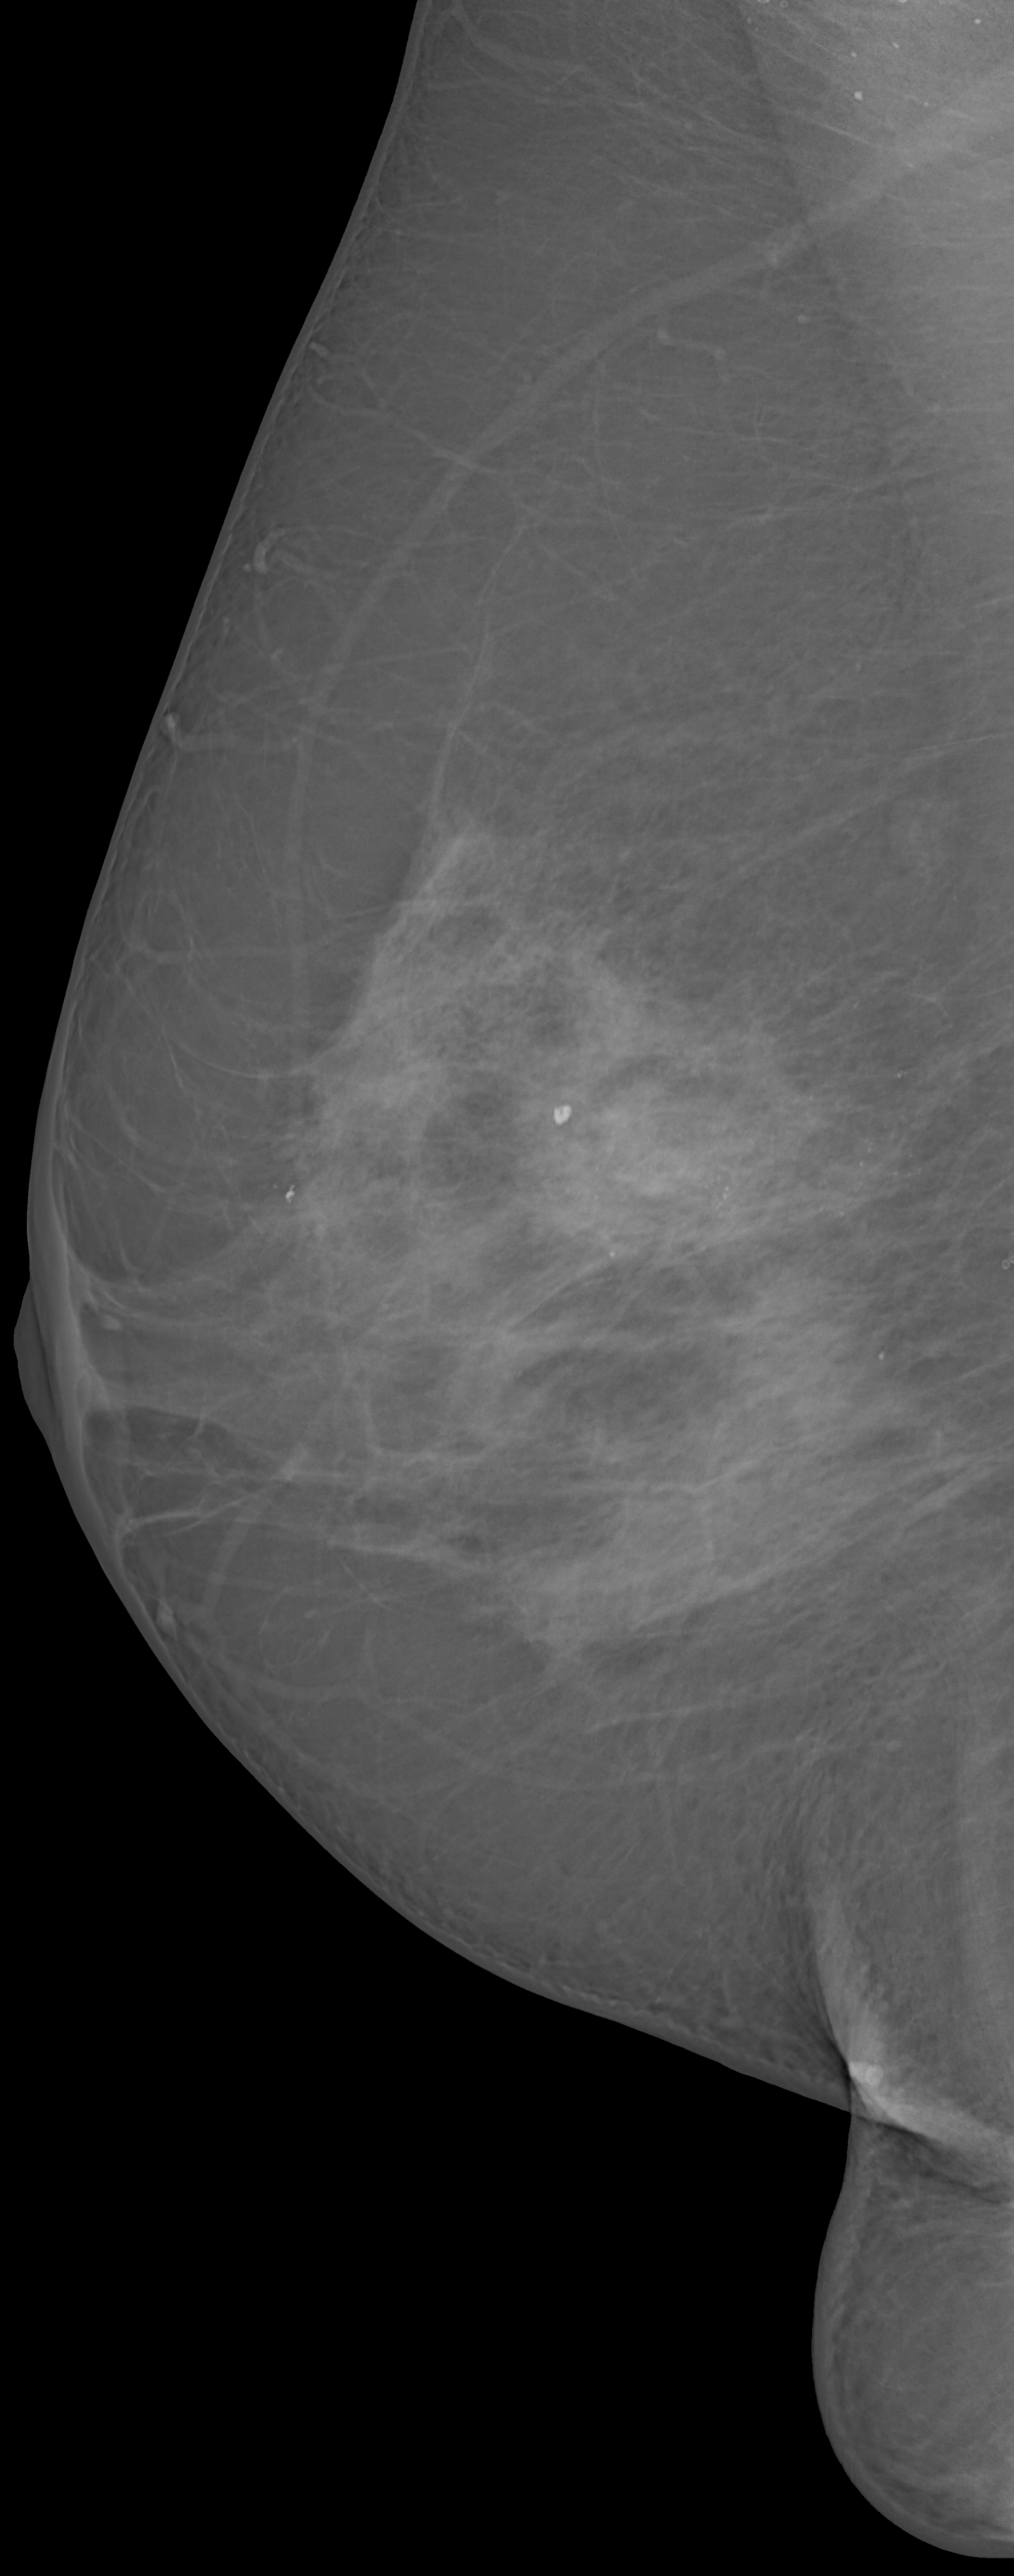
This is the mediolateral oblique (MLO) view of the right breast.
The image comes from a Philips system.
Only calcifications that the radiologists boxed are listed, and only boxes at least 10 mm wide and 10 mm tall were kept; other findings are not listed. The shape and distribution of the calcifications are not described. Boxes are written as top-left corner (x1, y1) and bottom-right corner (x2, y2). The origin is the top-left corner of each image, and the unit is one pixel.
Calcifications are marked in image 1 (one box): {"x1": 598, "y1": 1051, "x2": 959, "y2": 1263}.
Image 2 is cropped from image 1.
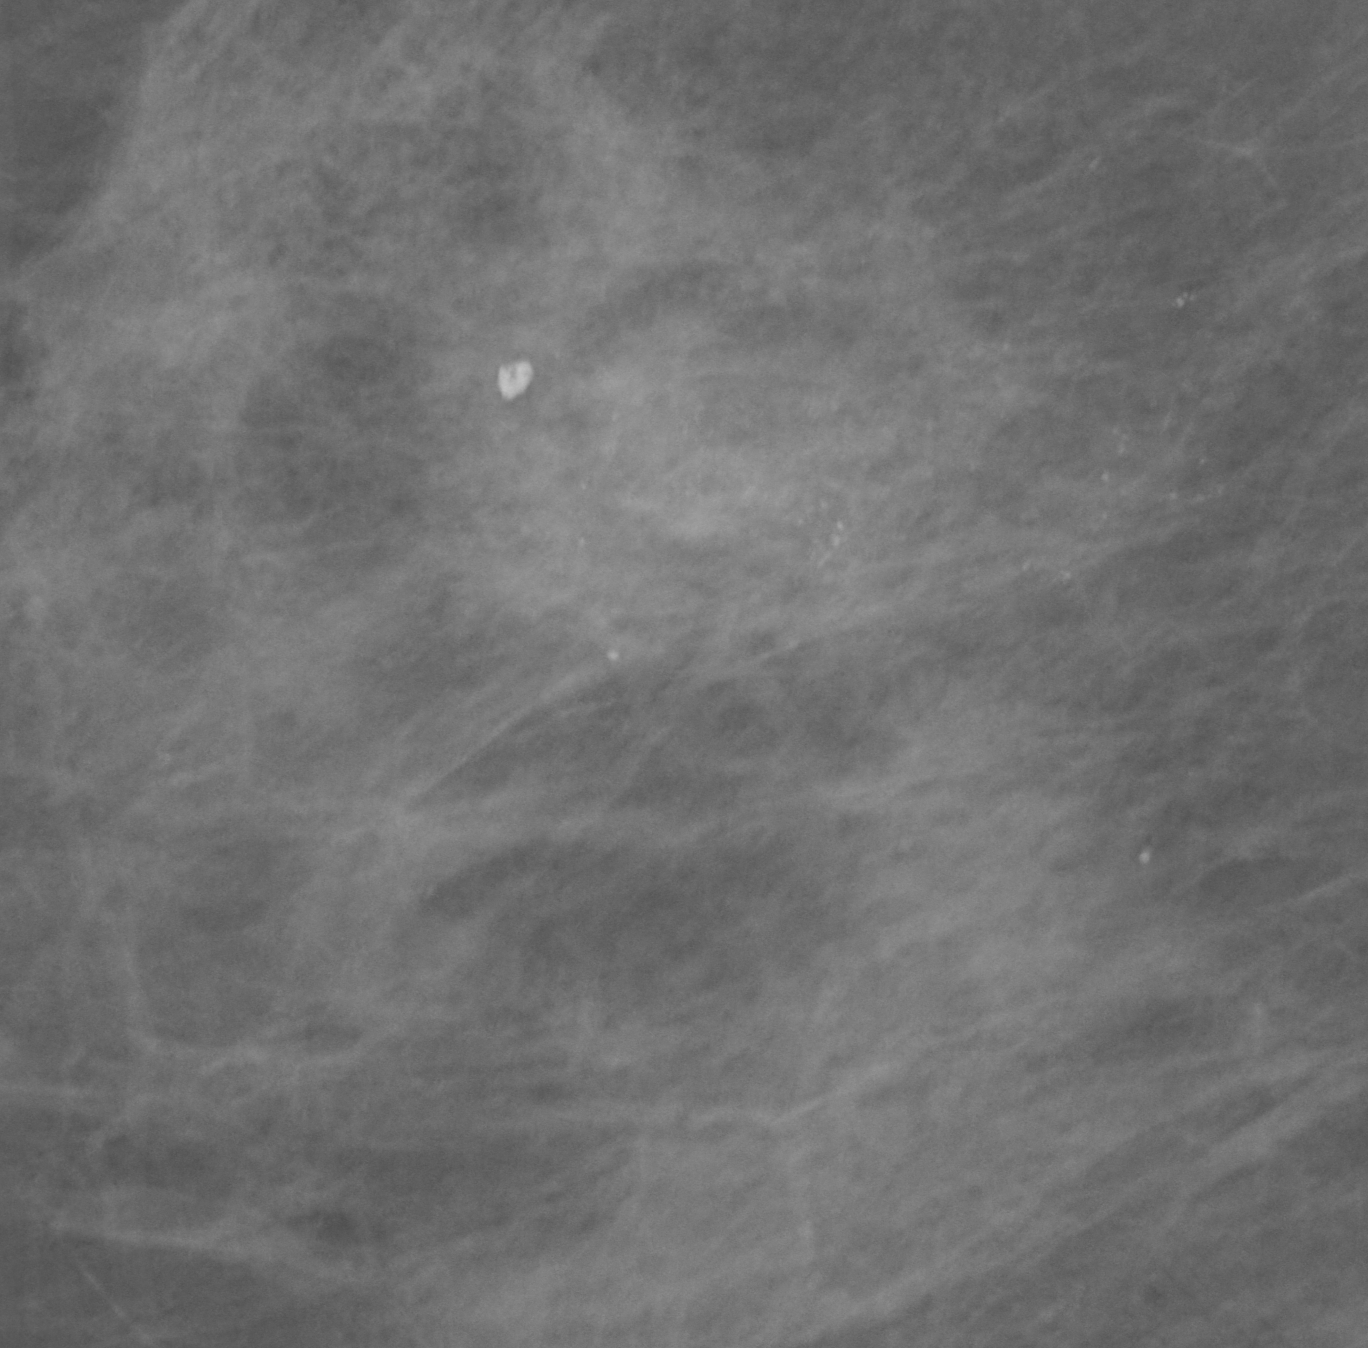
The radiologists marked calcifications in image 2: {"x1": 586, "y1": 254, "x2": 1299, "y2": 672}.